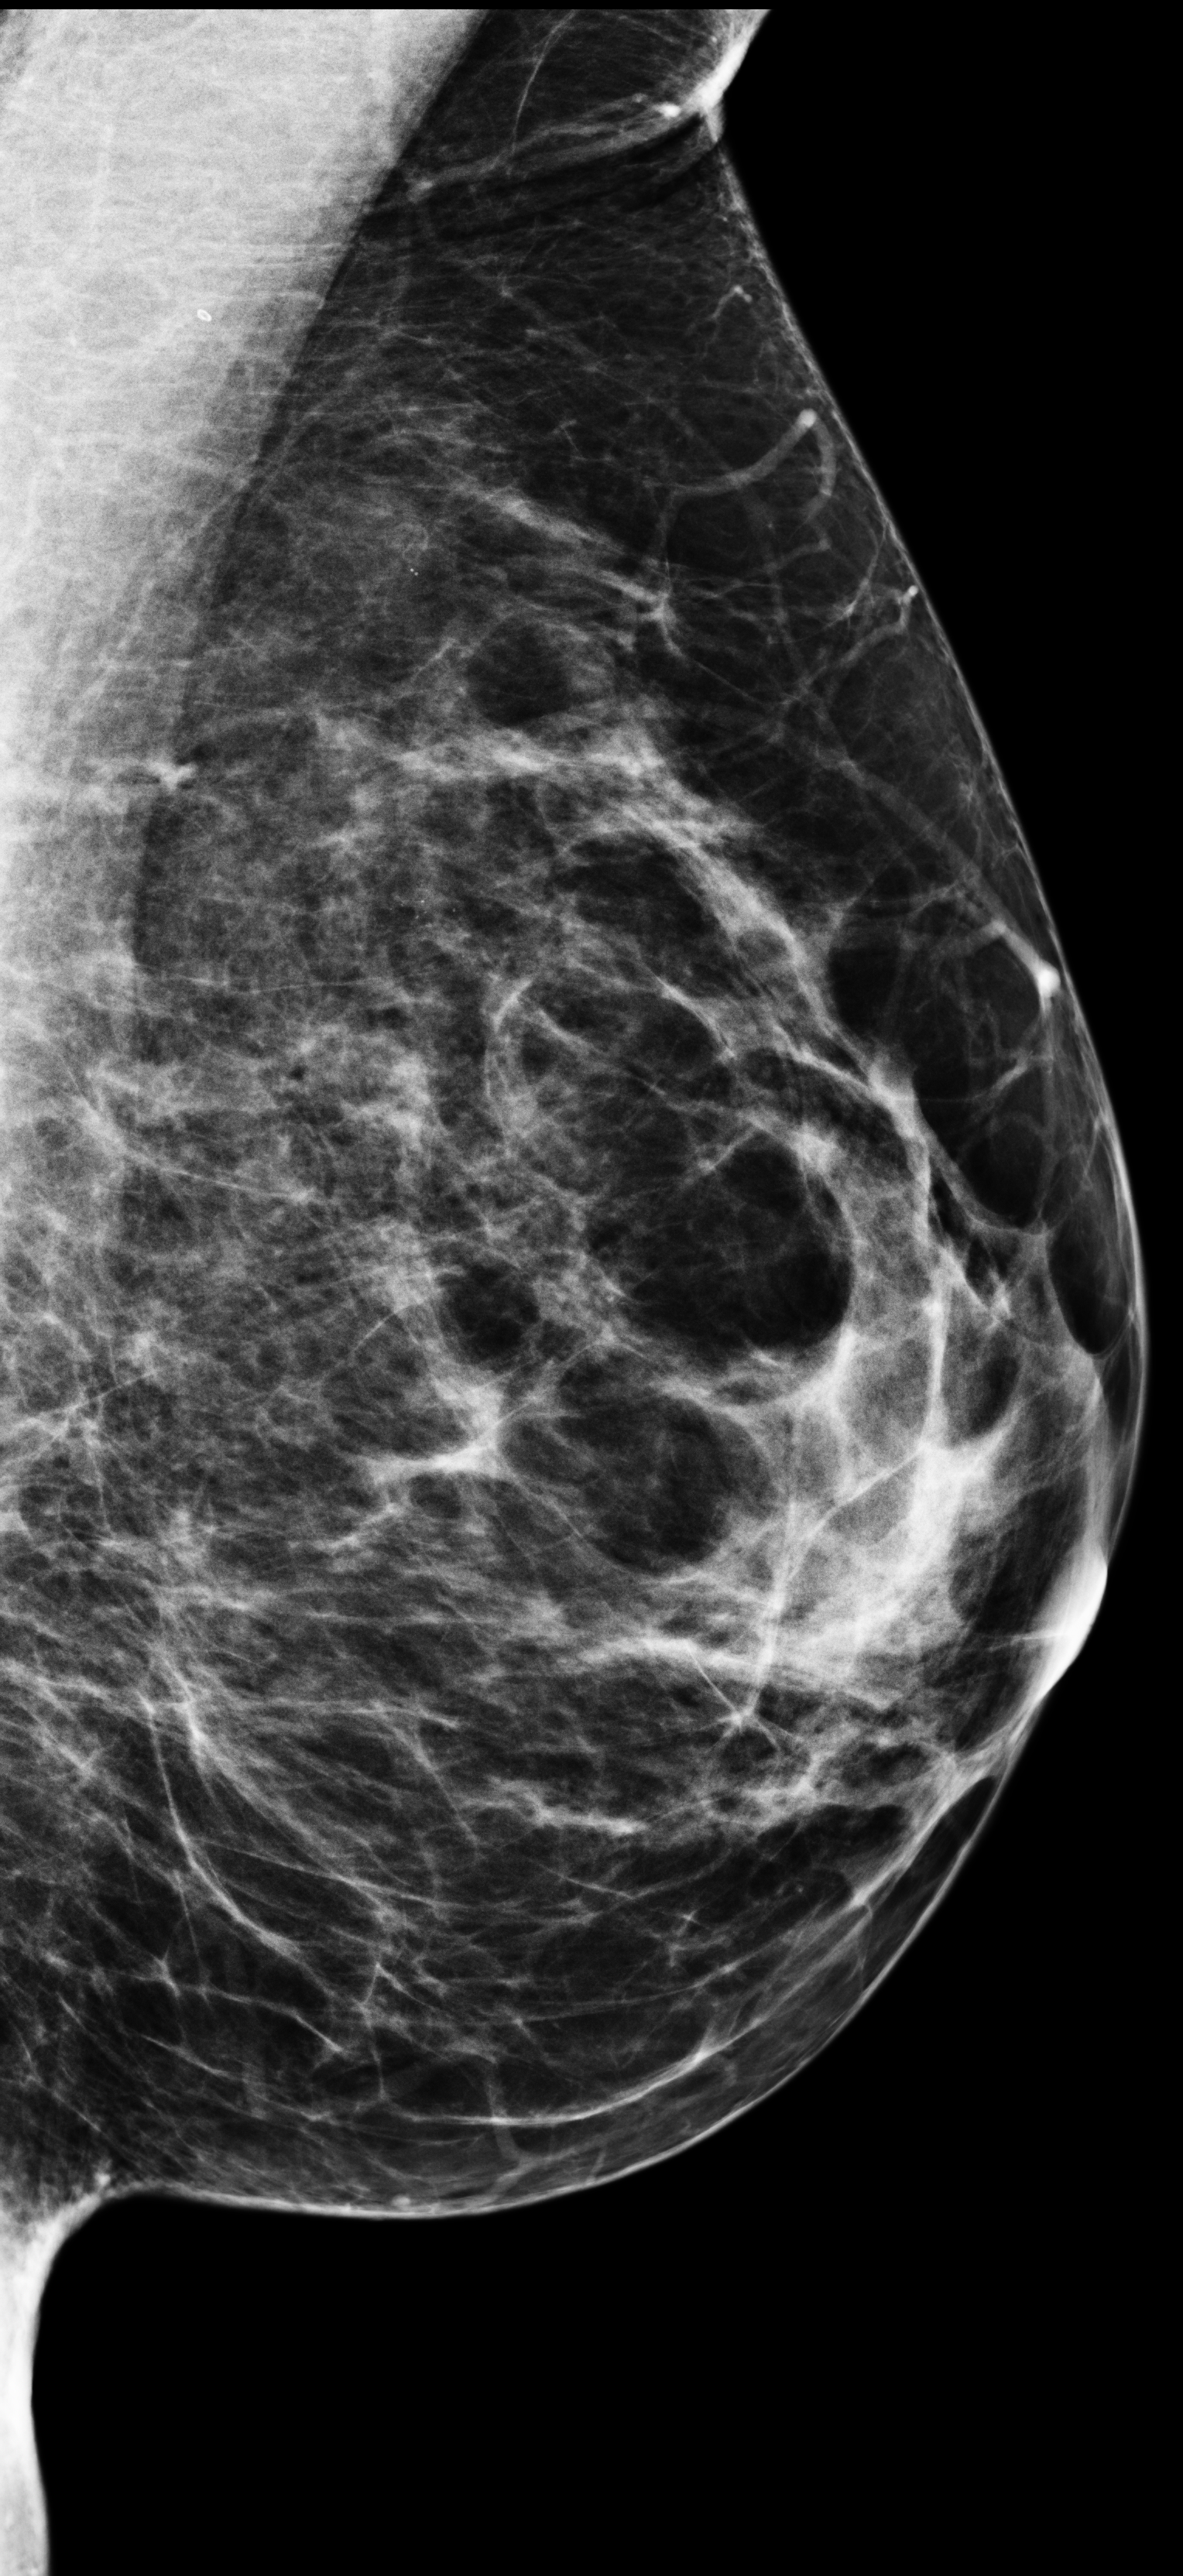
Mammogram of the left breast, MLO view.
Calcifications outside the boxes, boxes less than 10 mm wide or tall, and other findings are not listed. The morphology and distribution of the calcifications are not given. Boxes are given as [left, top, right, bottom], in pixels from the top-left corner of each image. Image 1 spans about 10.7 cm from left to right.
{"image": 1, "finding": "microcalcifications", "boxes": [[372, 866, 610, 1069]], "box_sizes": ["21 x 18 mm"]}
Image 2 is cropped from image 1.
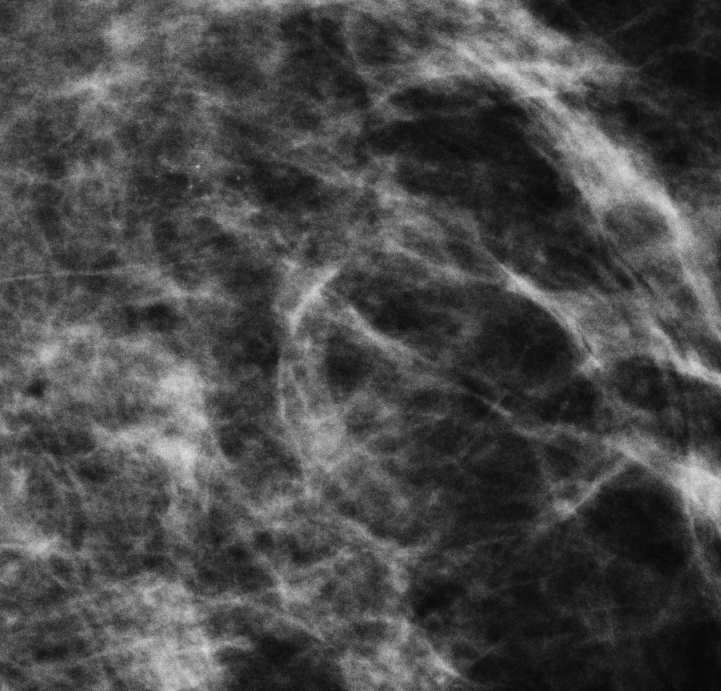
{"image": 2, "finding": "microcalcifications", "boxes": [[133, 121, 440, 383]]}